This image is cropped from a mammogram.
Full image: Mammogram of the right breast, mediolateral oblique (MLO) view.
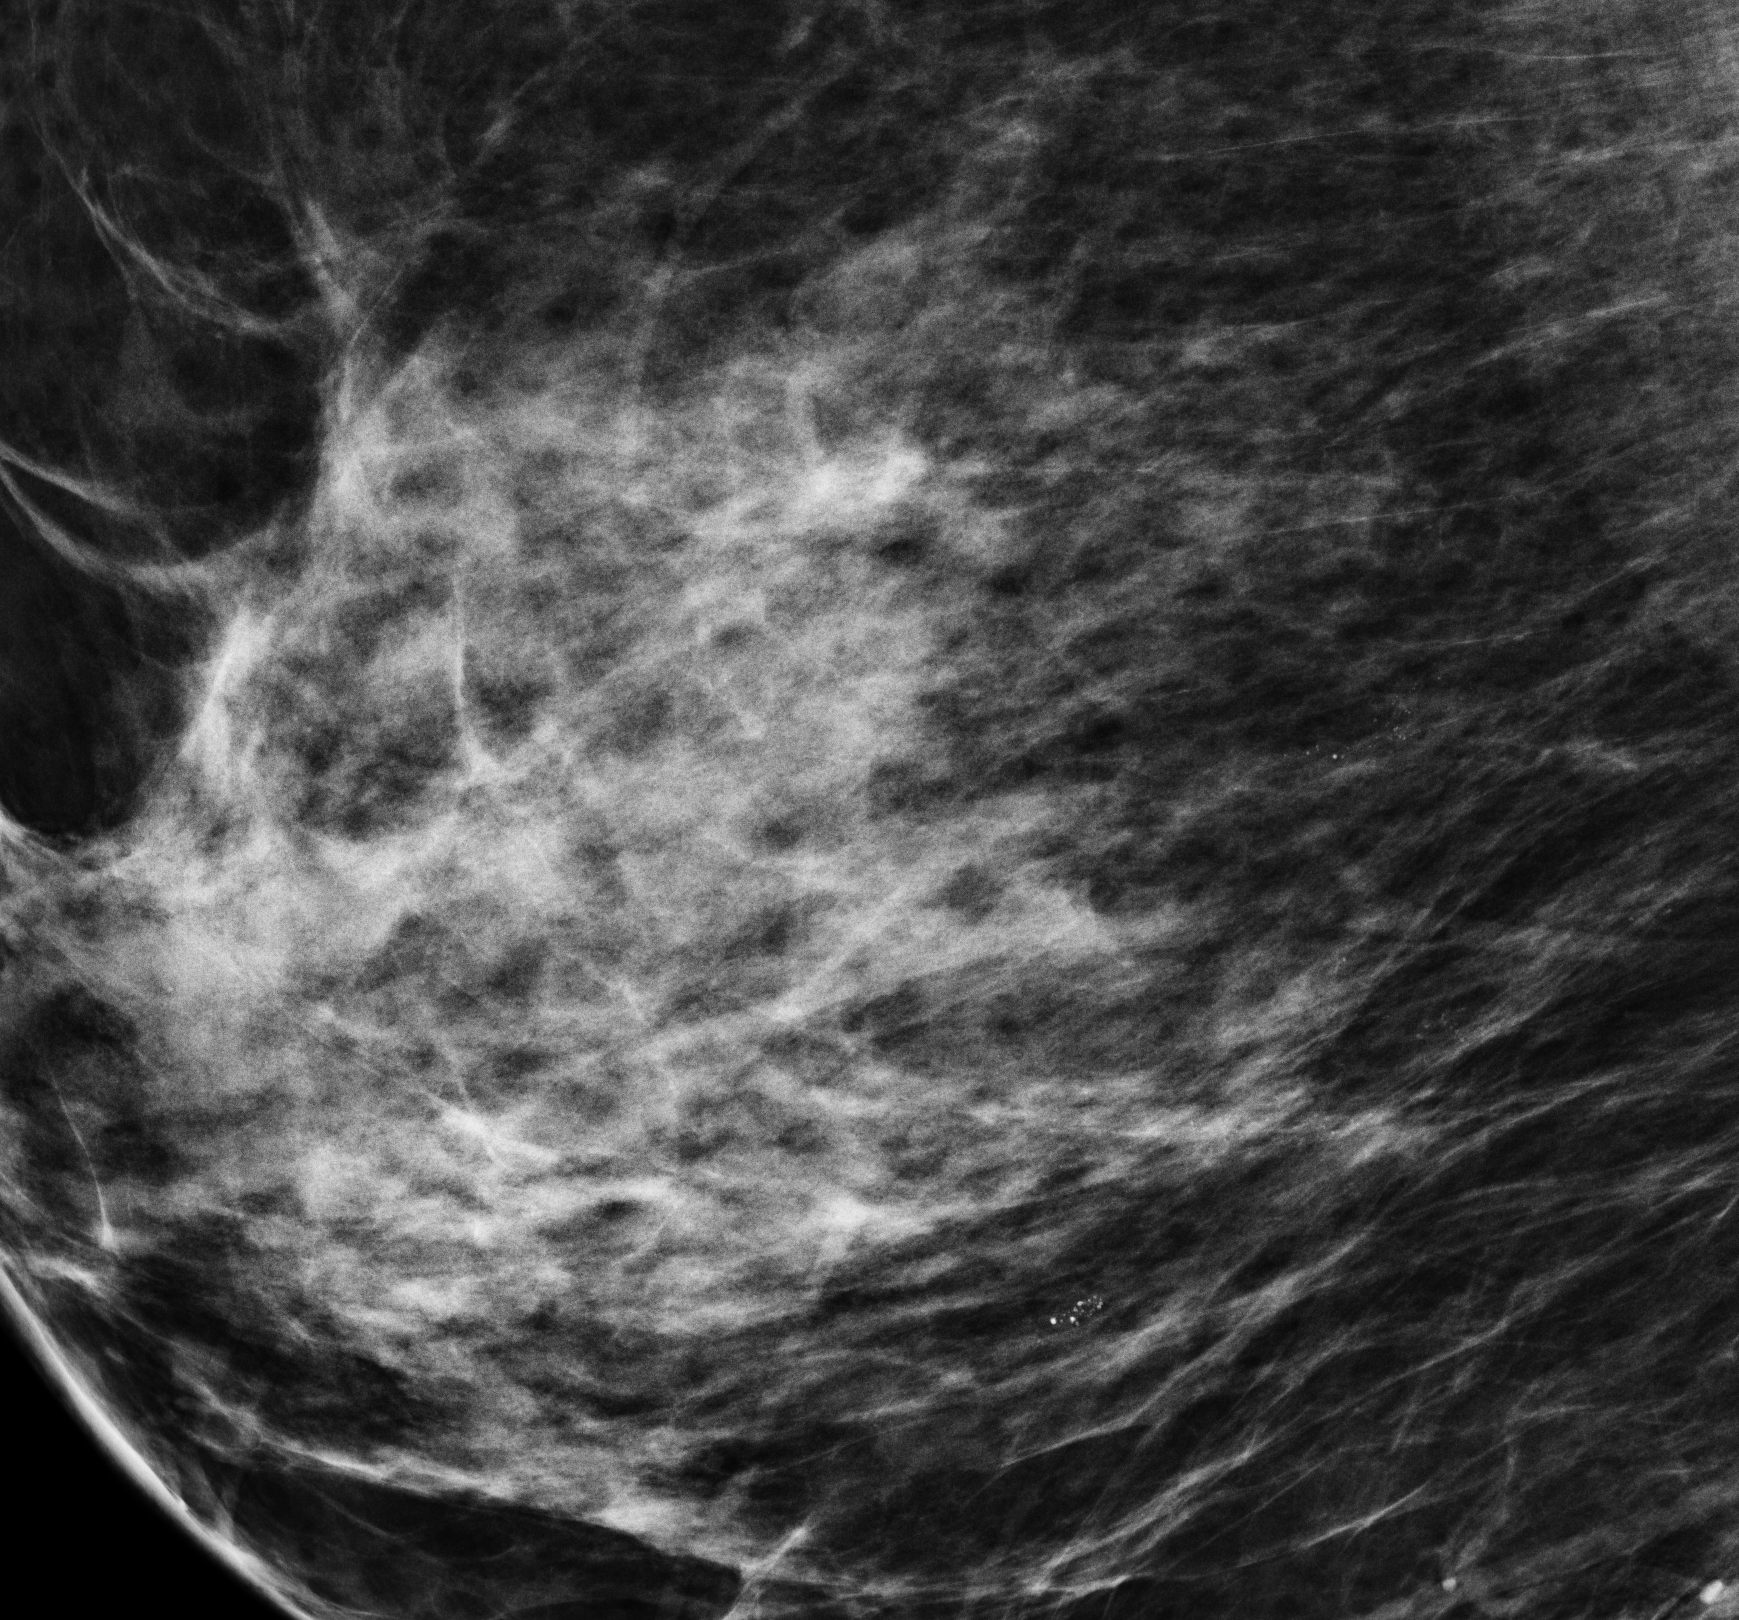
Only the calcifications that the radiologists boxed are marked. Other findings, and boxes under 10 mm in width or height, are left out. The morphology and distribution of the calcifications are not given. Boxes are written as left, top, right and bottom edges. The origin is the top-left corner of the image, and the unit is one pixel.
In the image, two boxes mark calcifications, at {"left": 876, "top": 1203, "right": 1268, "bottom": 1439} and {"left": 1134, "top": 643, "right": 1545, "bottom": 861}.